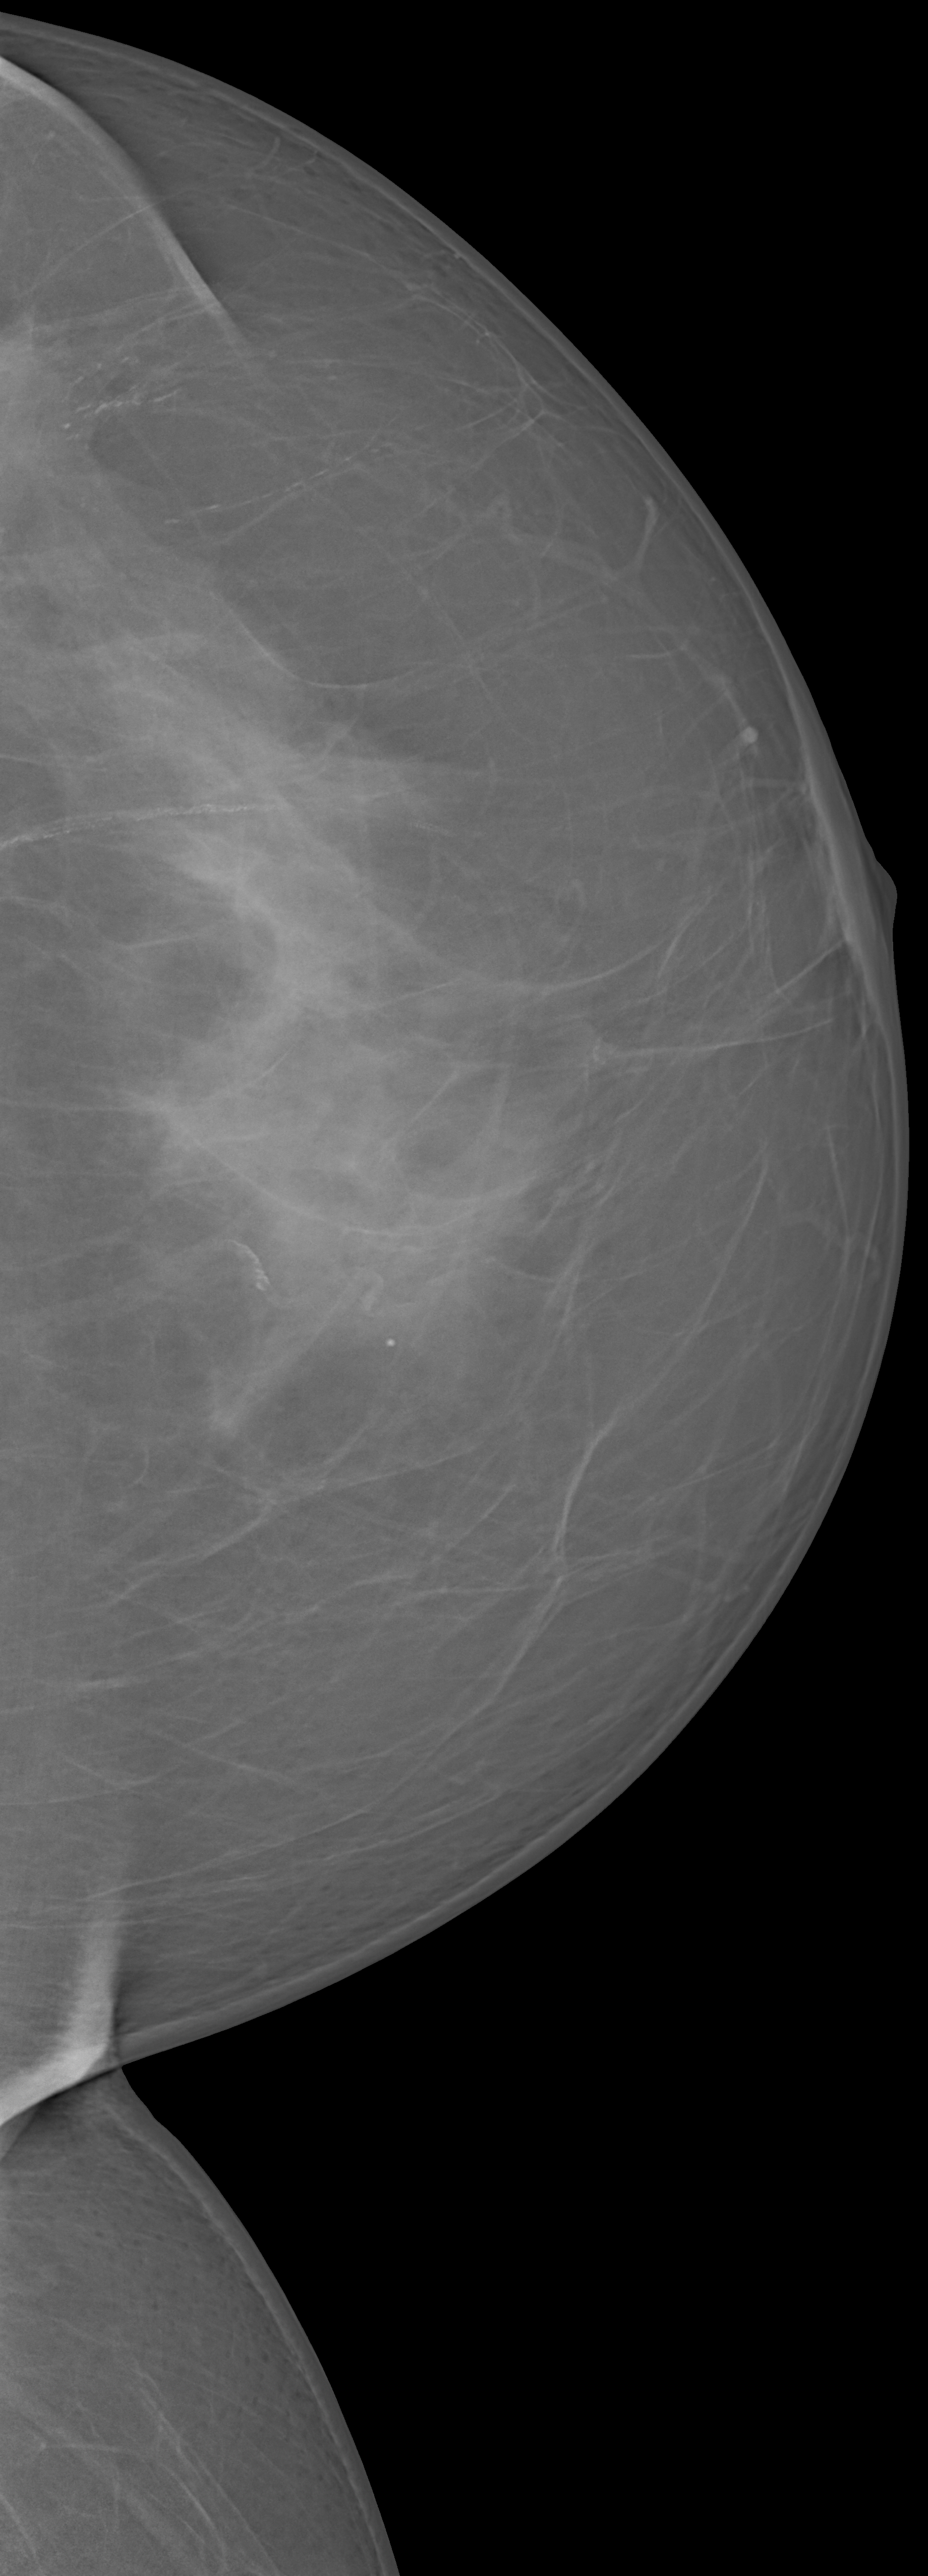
Digital mammography, left breast, craniocaudal (CC) projection.
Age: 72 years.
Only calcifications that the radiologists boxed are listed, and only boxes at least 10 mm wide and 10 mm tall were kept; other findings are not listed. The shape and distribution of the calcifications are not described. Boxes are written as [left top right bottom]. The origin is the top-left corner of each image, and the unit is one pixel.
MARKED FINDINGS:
Marked in image 1: calcifications, at [47 324 391 547].
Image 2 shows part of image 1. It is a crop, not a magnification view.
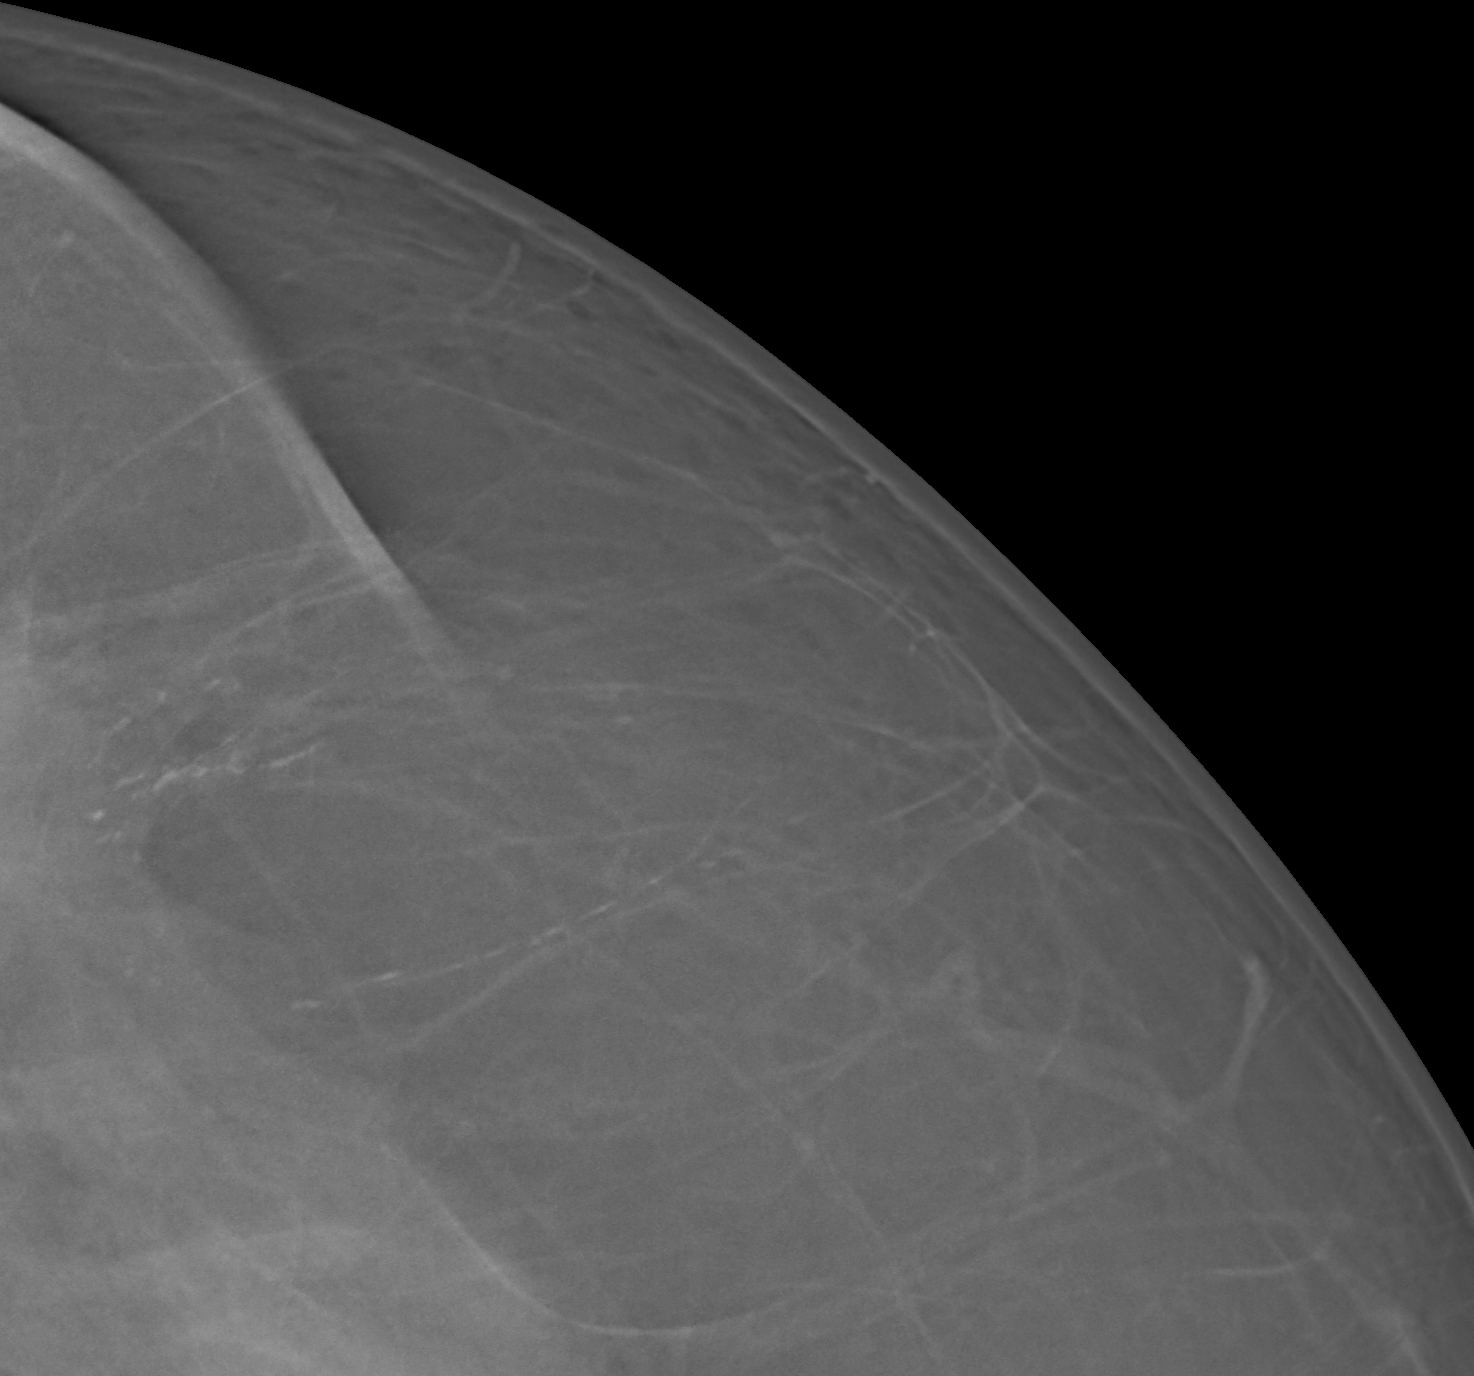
In image 2, the box around the marked calcifications lies at [59 613 740 1055].